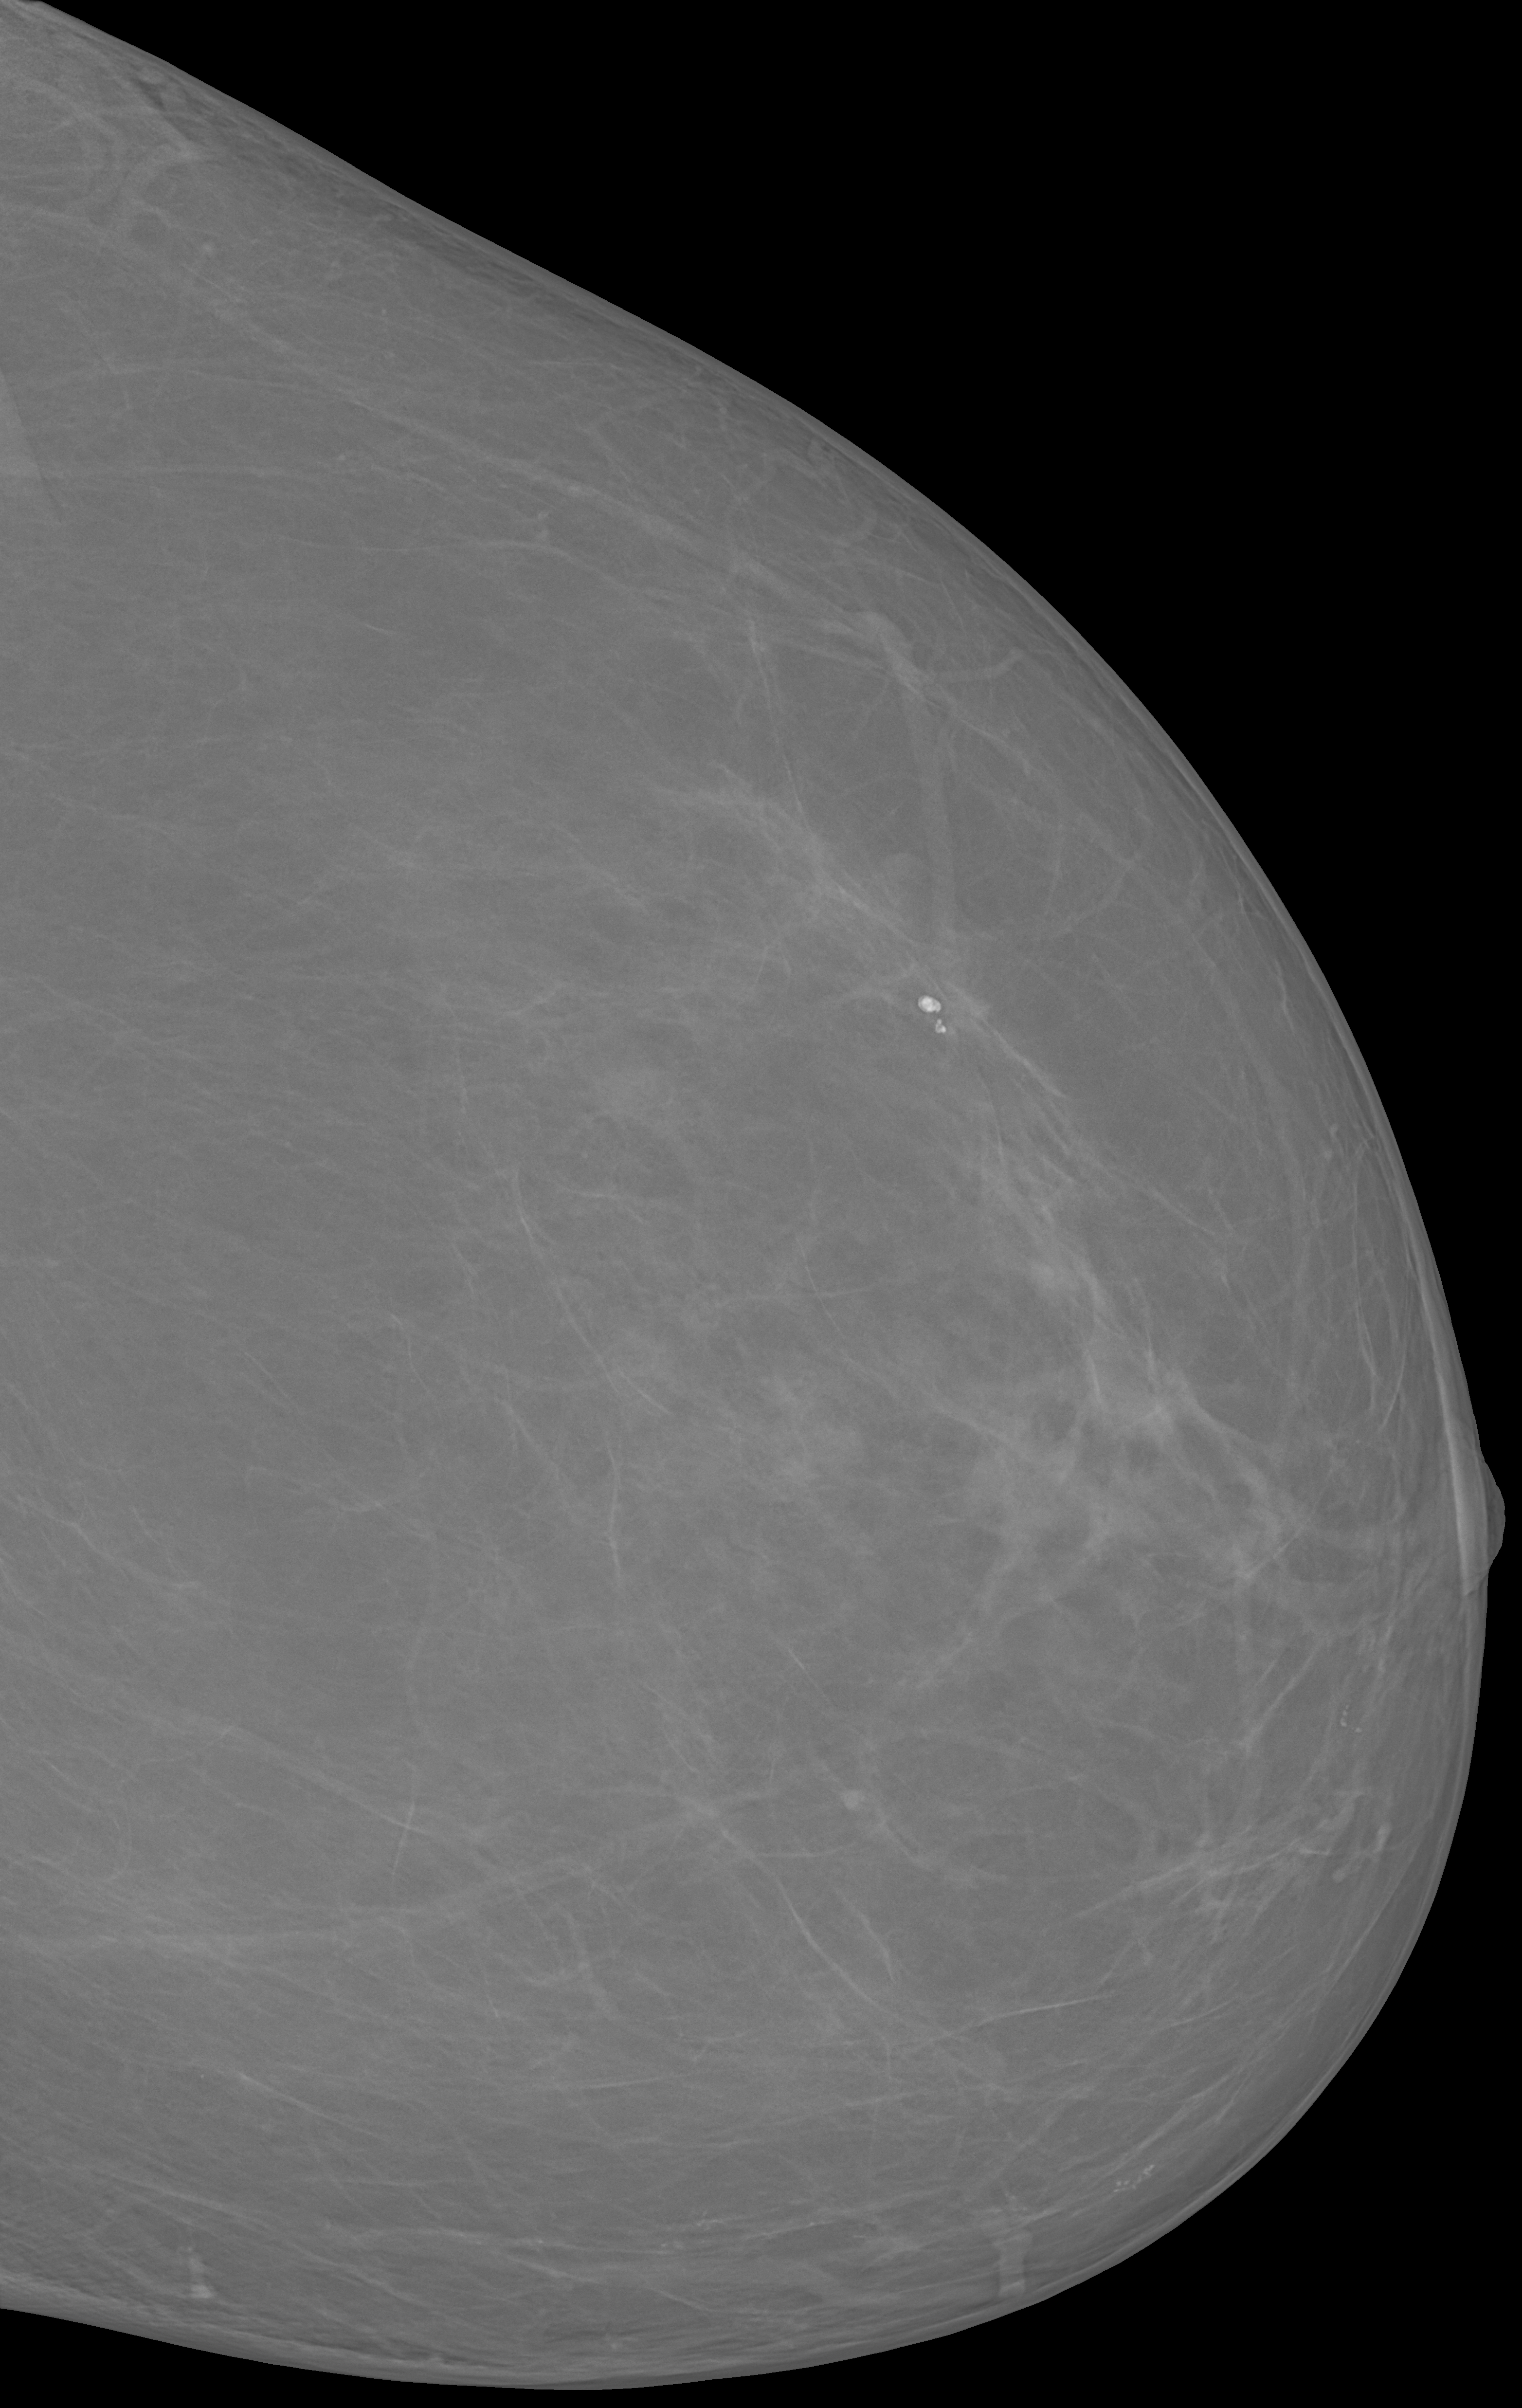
Craniocaudal view, left breast, digital mammogram.
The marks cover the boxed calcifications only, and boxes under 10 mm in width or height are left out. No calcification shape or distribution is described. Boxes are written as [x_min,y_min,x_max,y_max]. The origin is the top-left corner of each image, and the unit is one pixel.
Marked in image 1: microcalcifications, at [307,2113,1169,2340].
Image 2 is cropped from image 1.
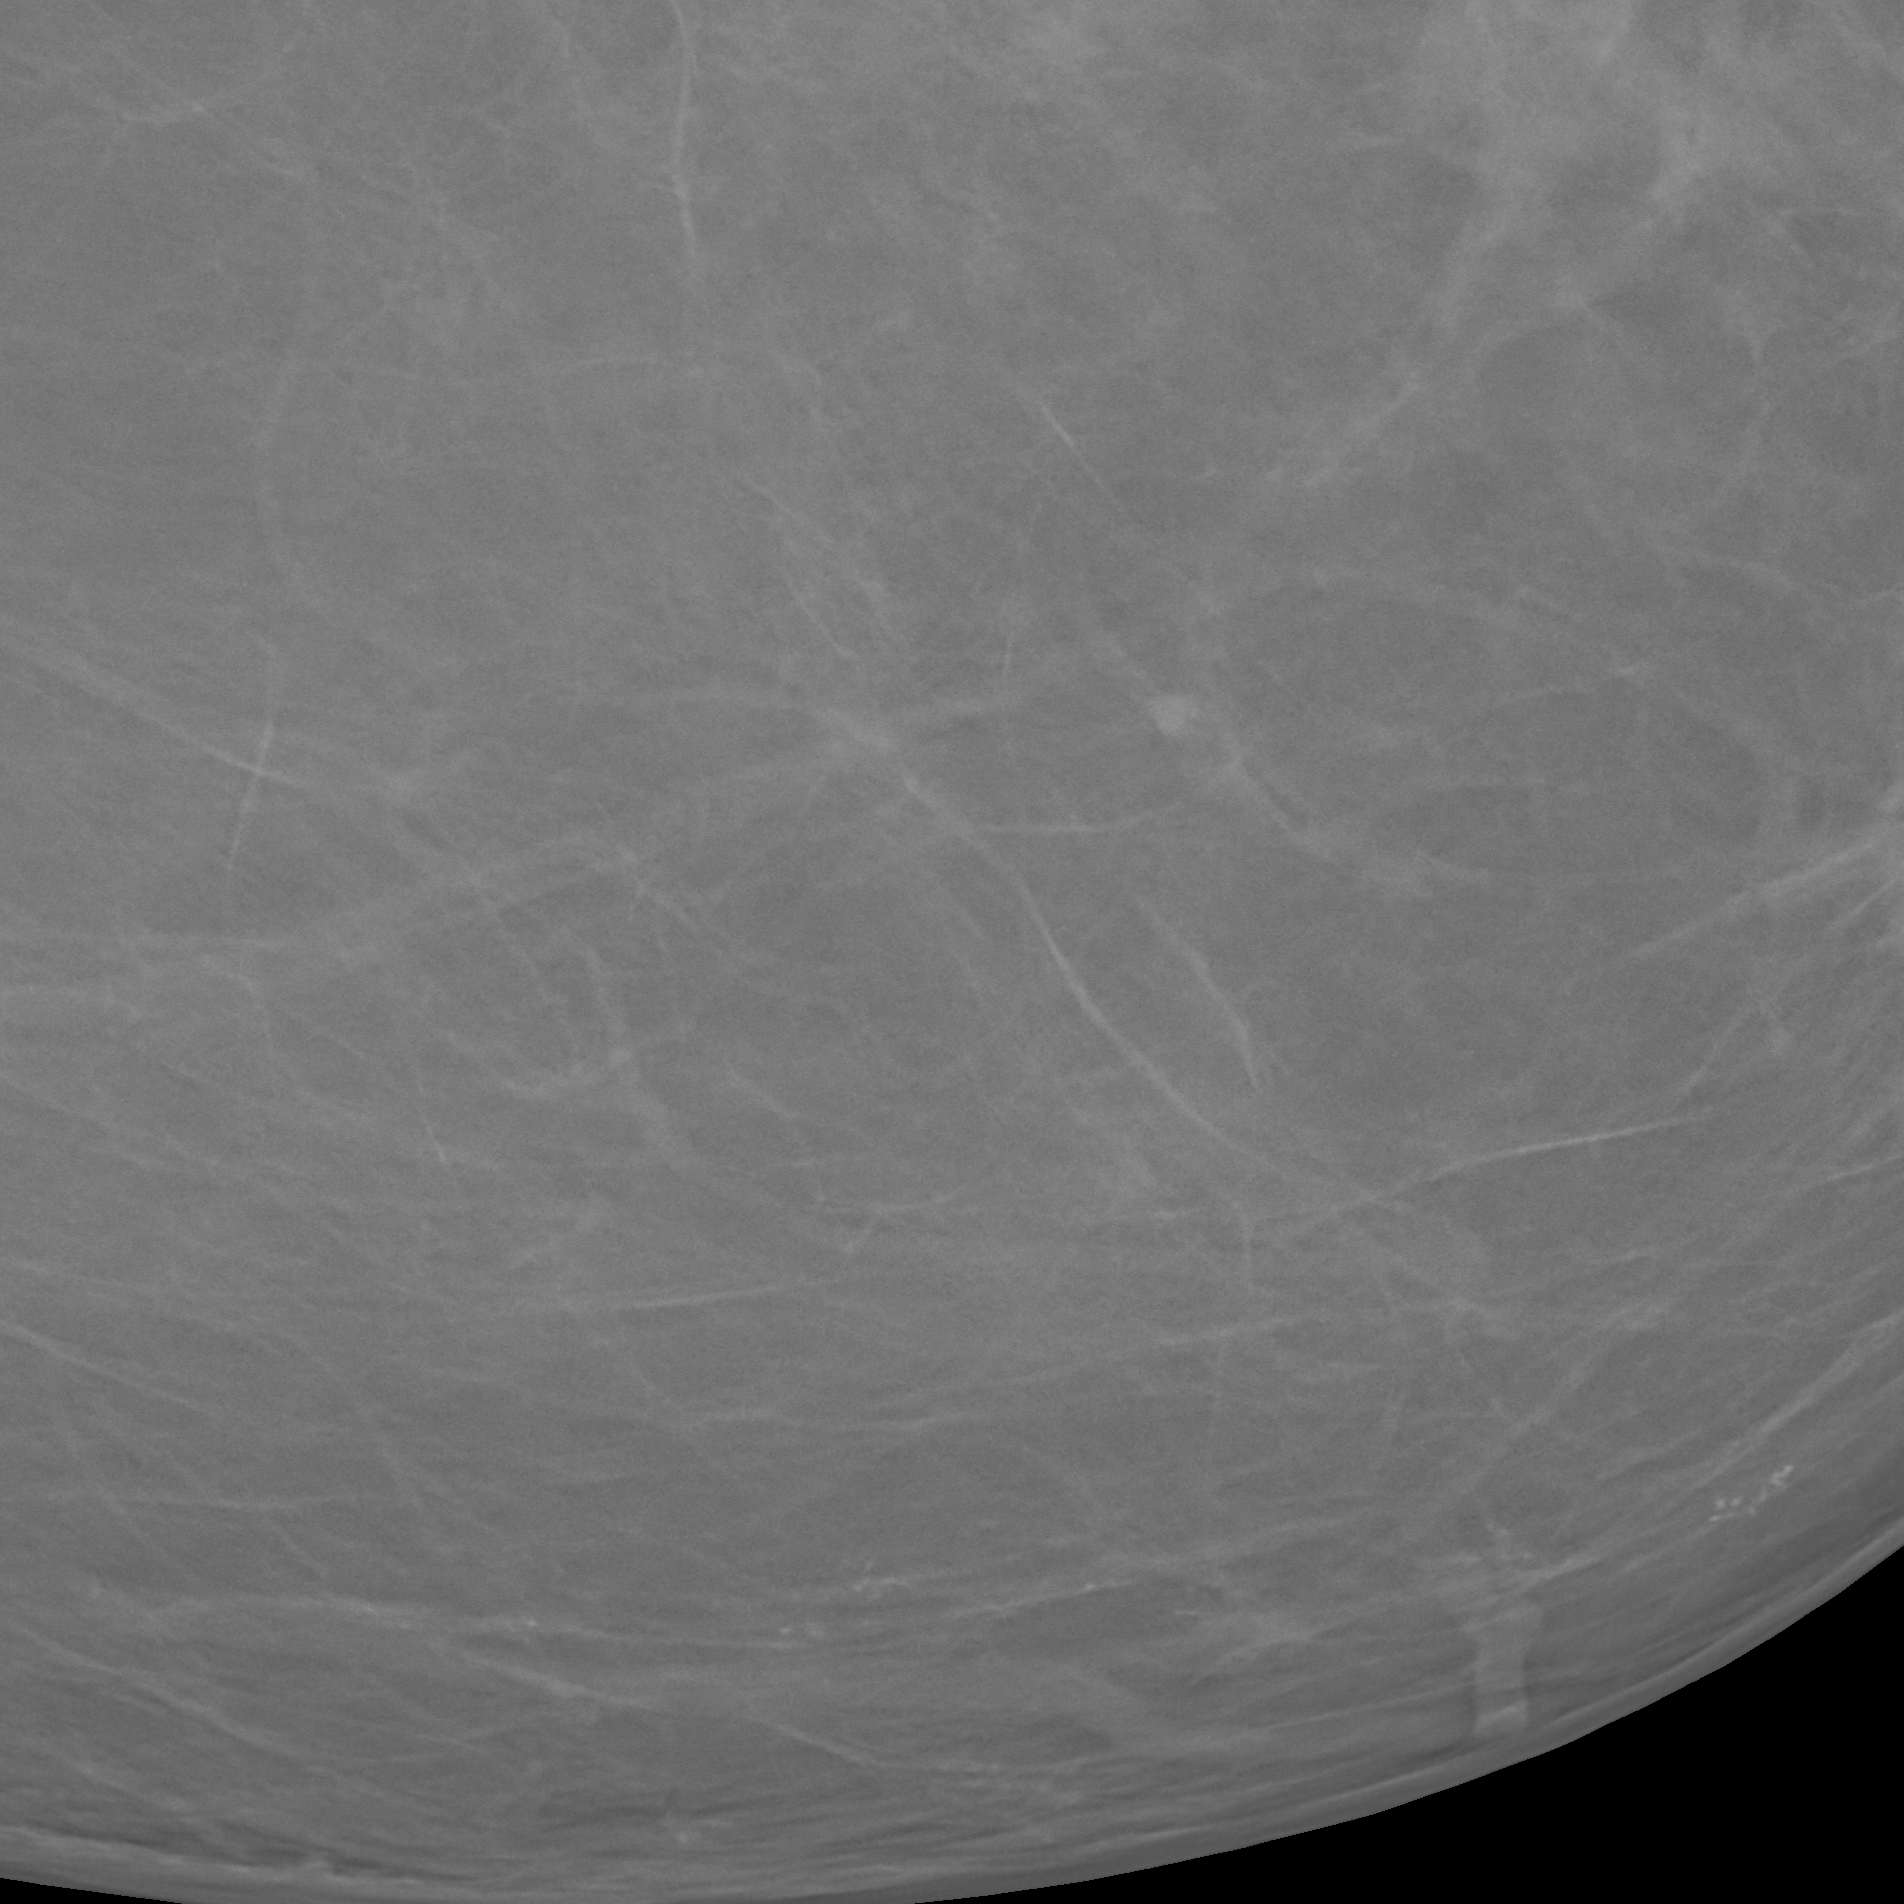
In image 2, the box around the marked calcifications lies at [52,1359,1823,1825].